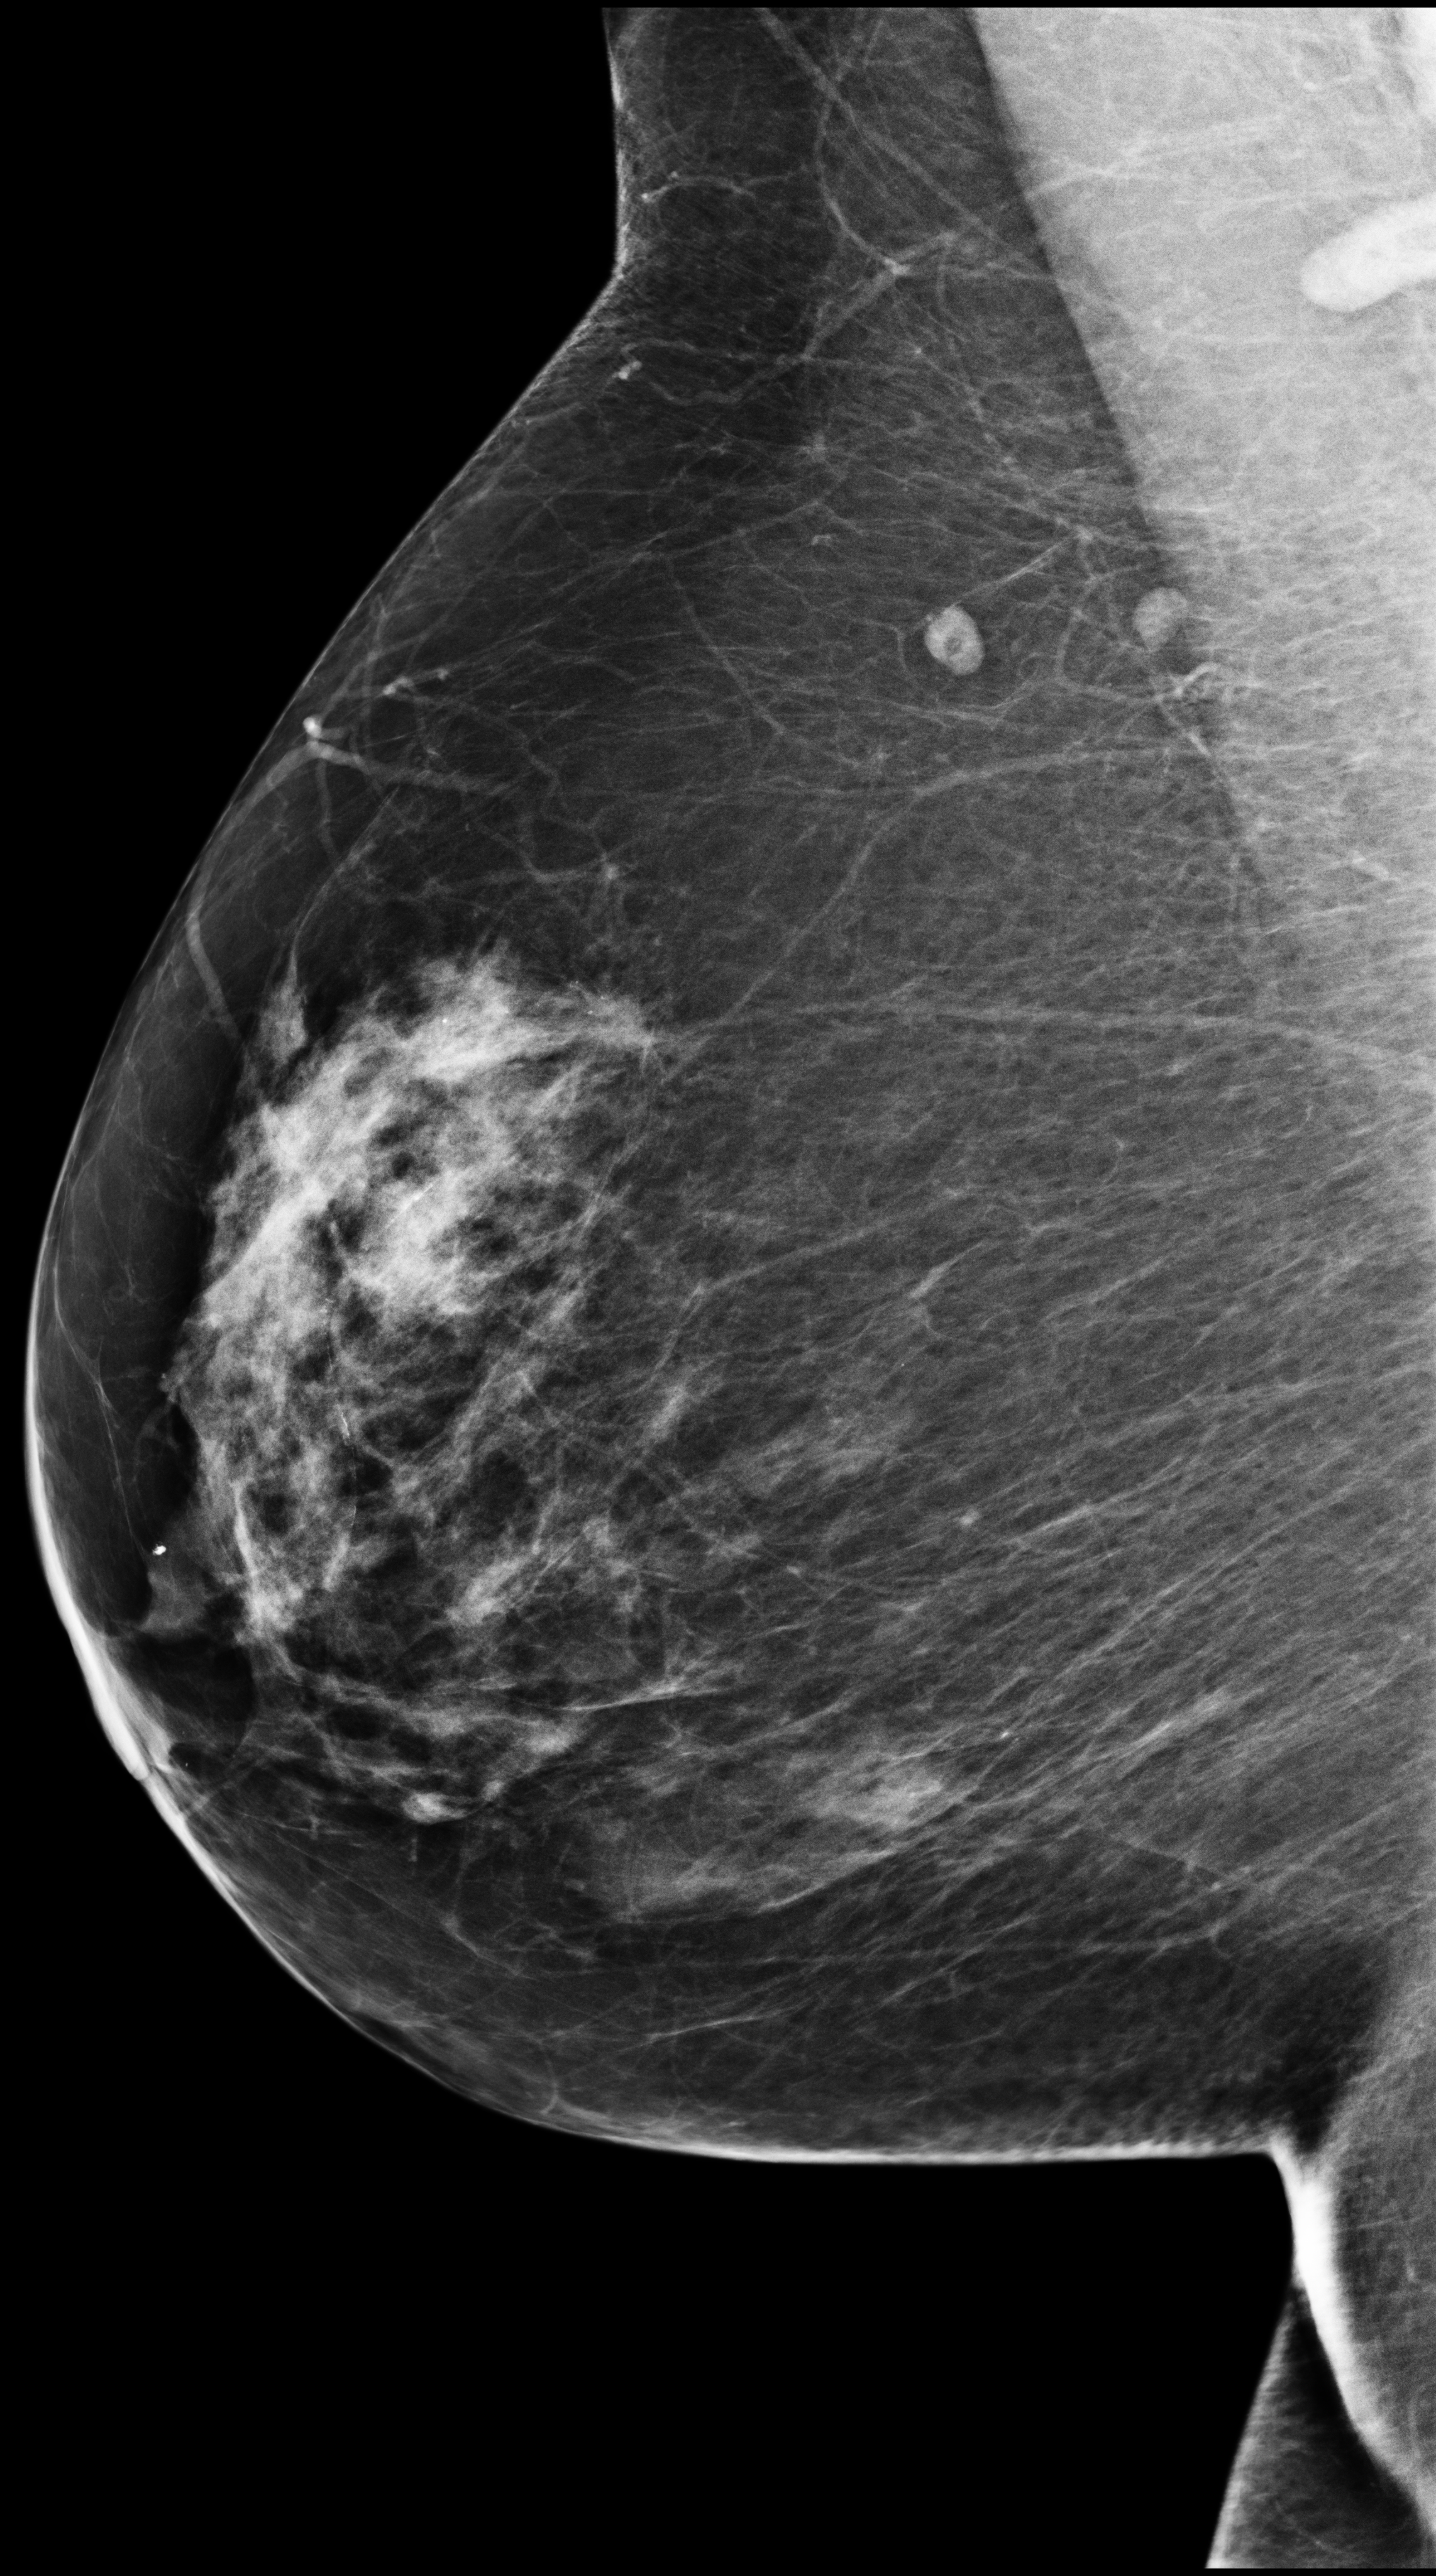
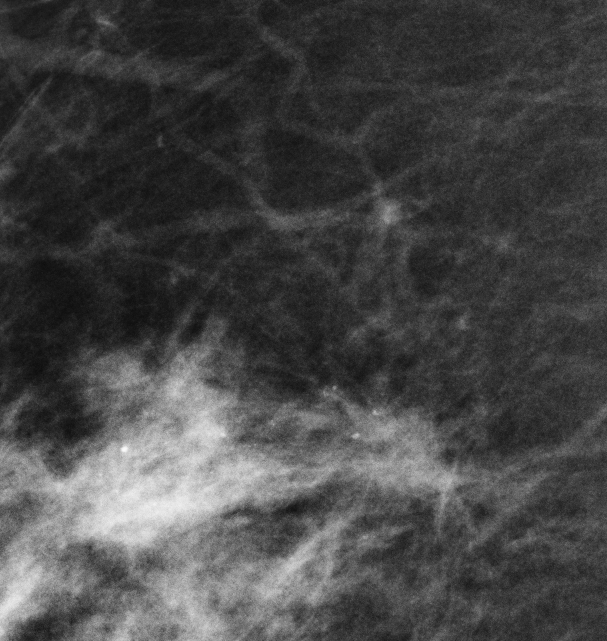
Mammogram of the right breast, mediolateral oblique view.
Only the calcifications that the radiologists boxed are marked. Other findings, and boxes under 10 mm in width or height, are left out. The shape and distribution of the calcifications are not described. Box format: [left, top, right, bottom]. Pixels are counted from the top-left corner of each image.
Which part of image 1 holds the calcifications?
Marked in image 1: microcalcifications, at [523, 976, 675, 1084].
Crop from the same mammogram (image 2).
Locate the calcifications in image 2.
Within this crop (image 2) the box around the marked calcifications lies at [249, 378, 490, 550].